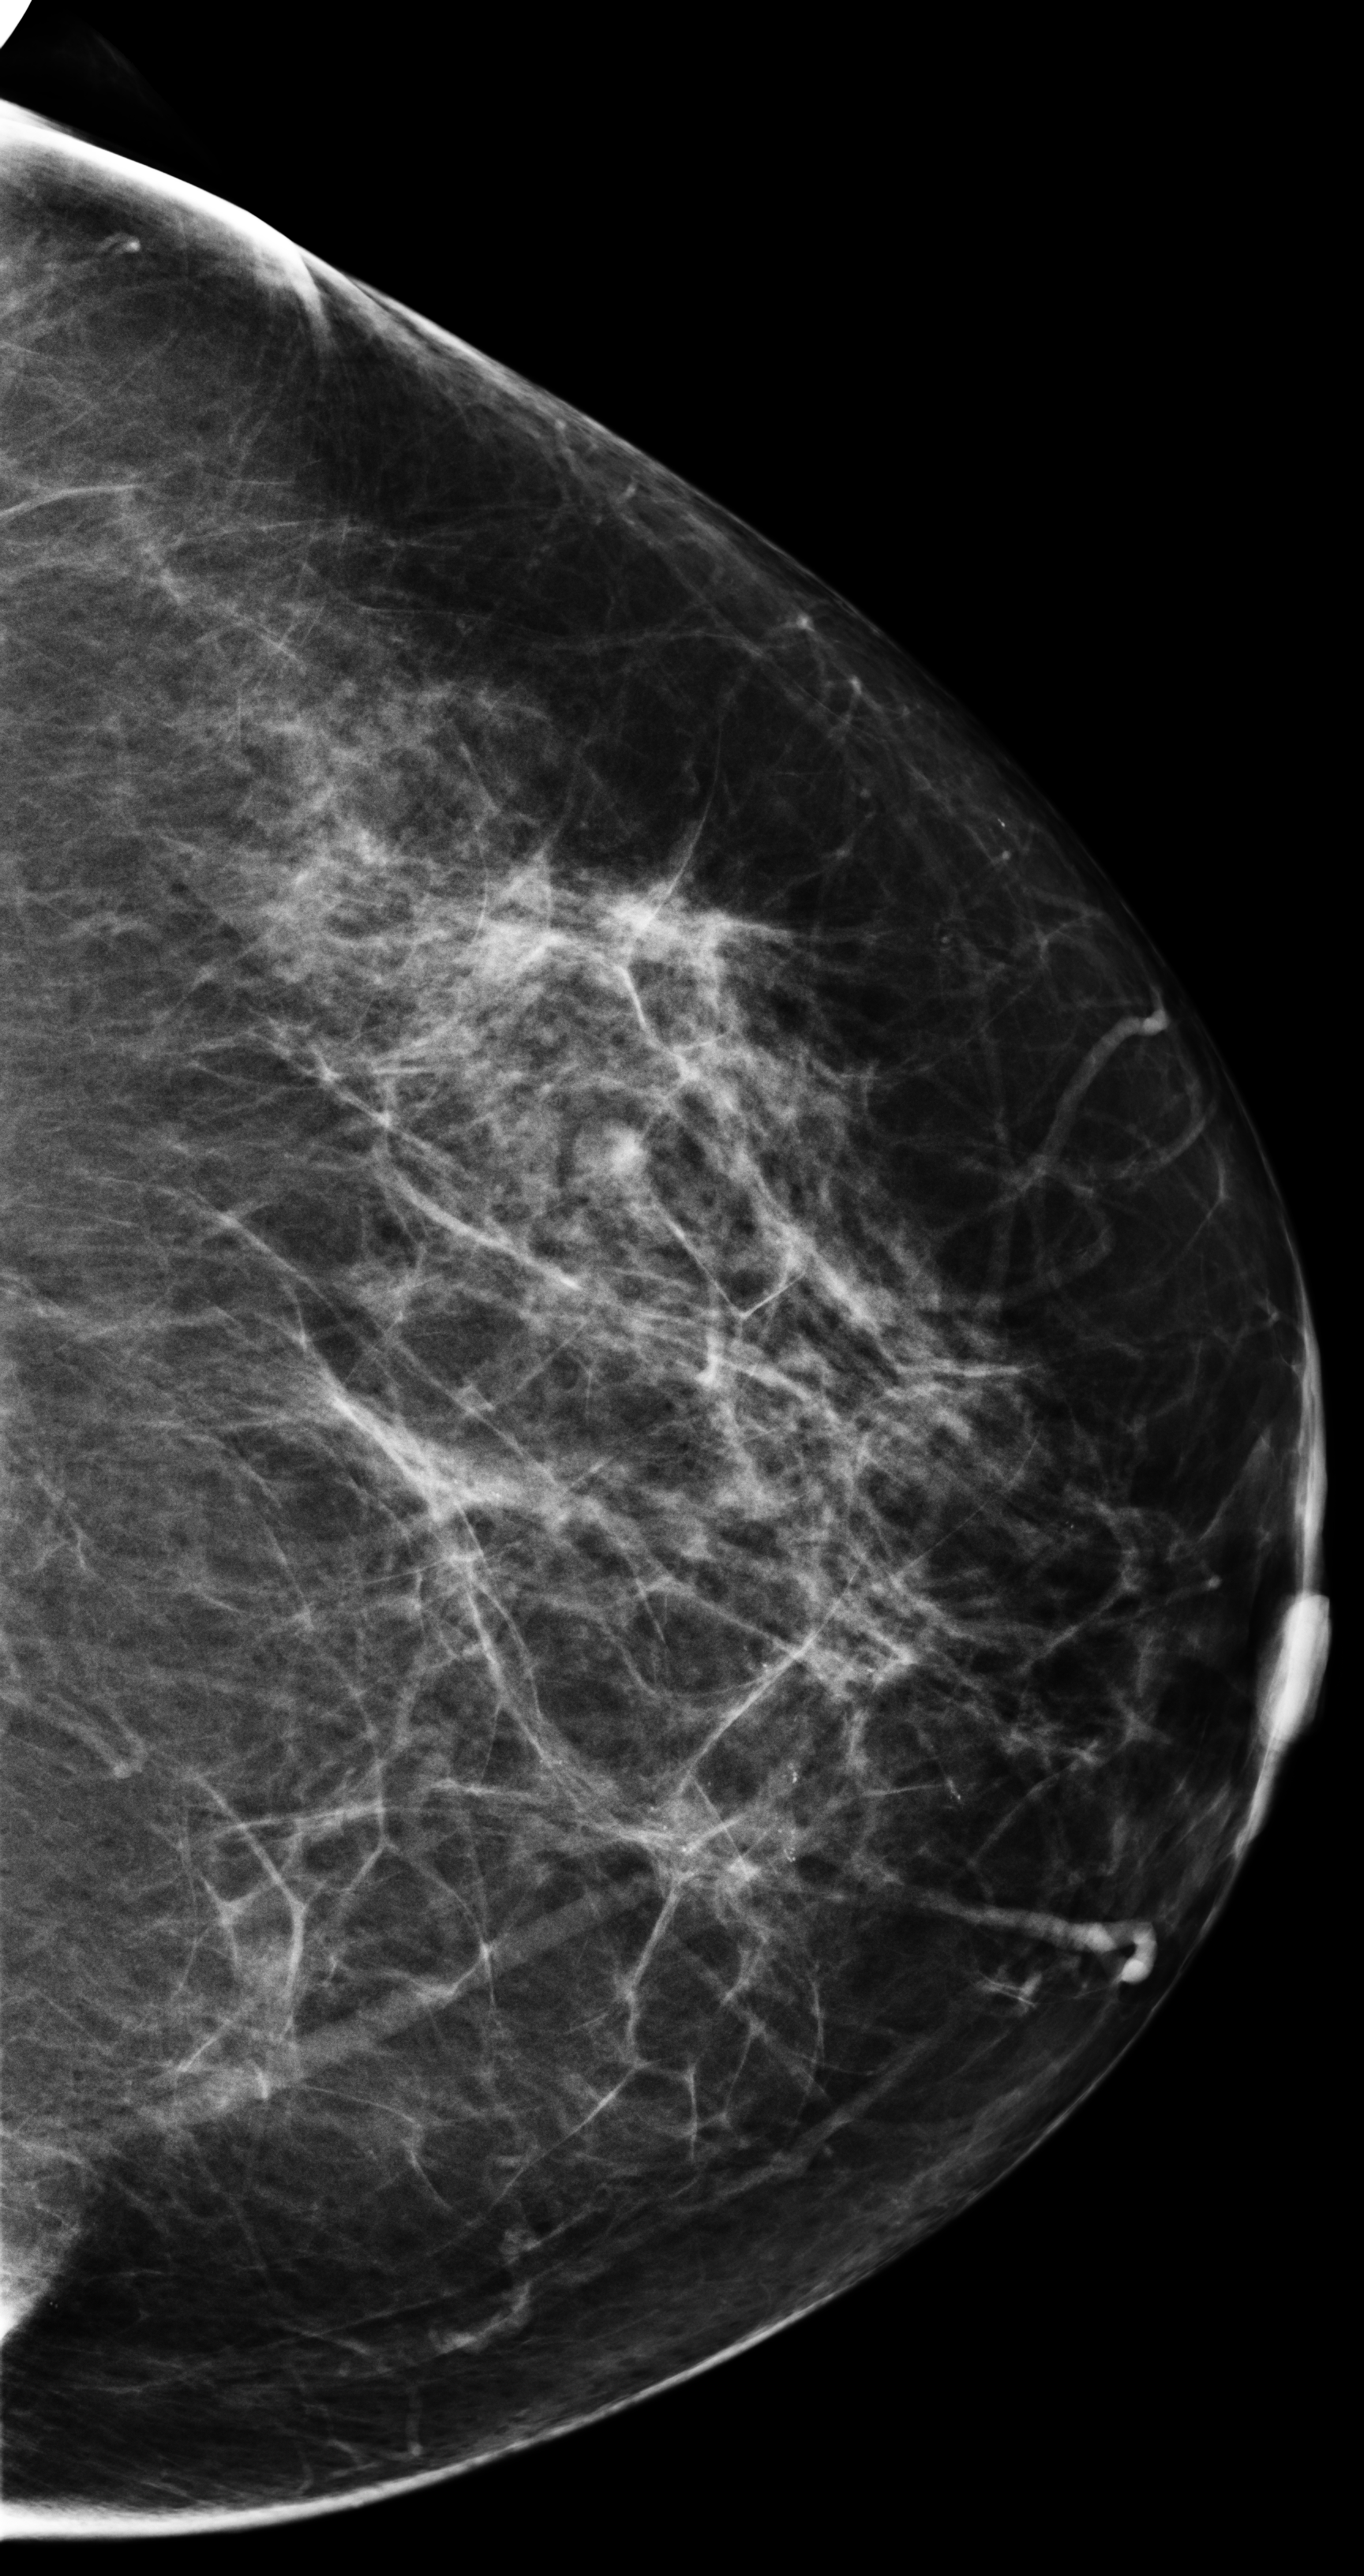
Left CC mammogram.
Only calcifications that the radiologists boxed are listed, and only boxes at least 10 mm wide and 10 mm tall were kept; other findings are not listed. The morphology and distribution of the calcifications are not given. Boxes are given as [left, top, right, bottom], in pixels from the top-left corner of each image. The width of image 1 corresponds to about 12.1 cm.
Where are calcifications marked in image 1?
Marked in image 1: calcifications, at [549, 1736, 865, 1938].
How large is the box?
The box measures about 28 x 18 mm (width x height).
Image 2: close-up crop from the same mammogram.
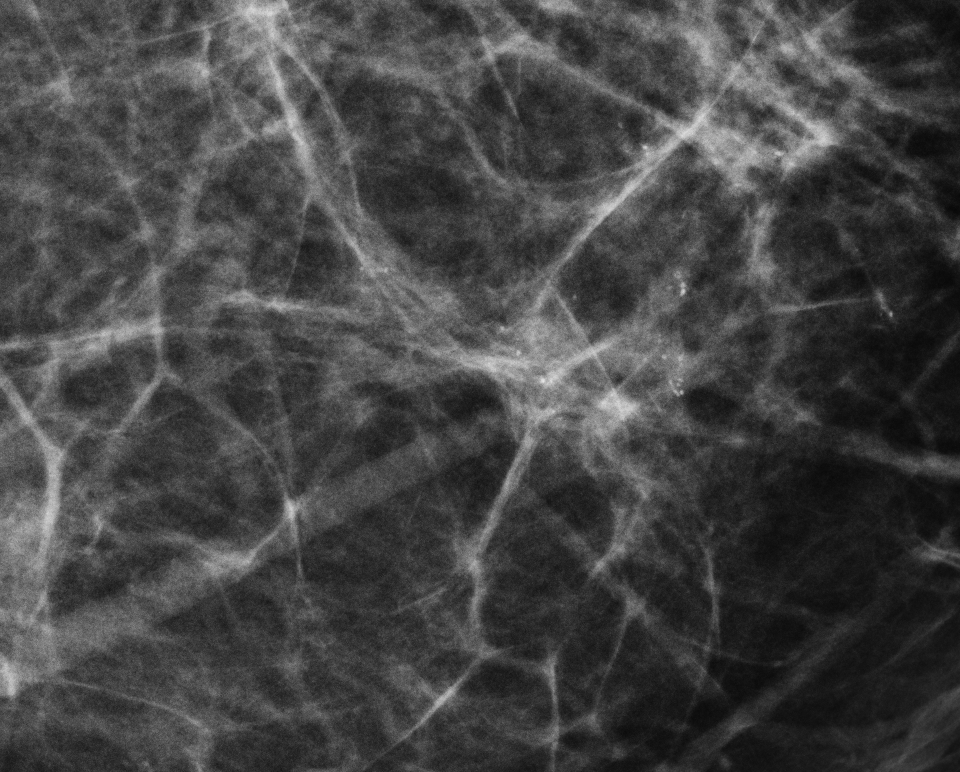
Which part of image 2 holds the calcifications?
The radiologists marked calcifications in image 2: [372, 237, 772, 493].